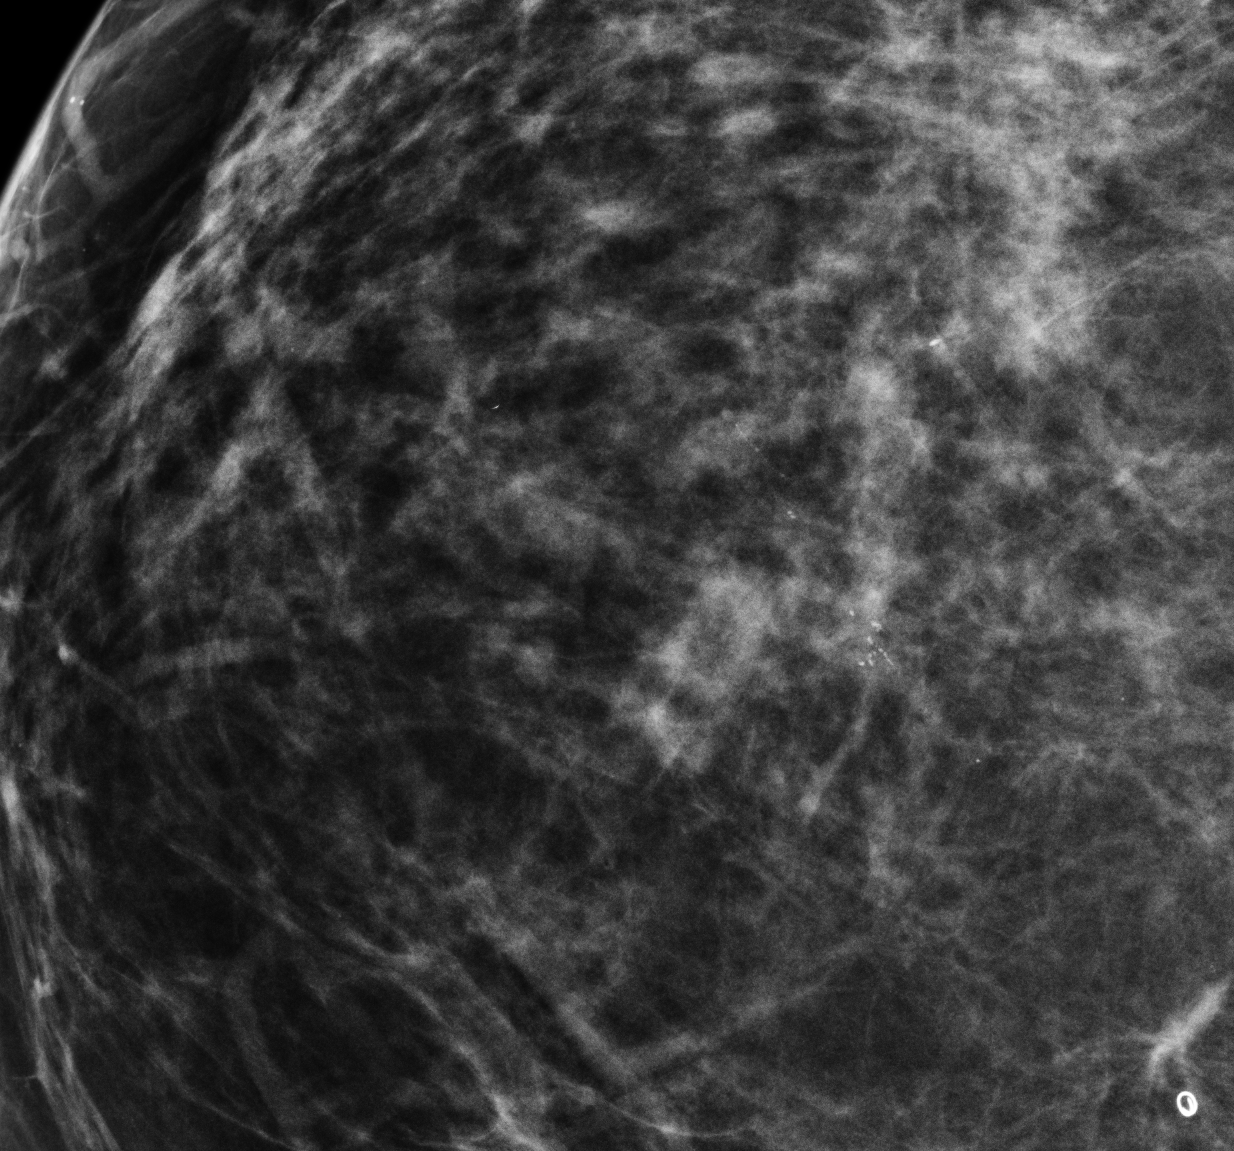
This image is cropped from a mammogram.
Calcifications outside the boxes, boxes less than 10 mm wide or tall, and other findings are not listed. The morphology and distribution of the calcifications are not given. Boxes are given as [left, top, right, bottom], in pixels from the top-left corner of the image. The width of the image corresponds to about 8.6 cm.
Marked: microcalcifications, at [709, 404, 907, 681].
Size of the box: about 14 x 19 mm (width x height).